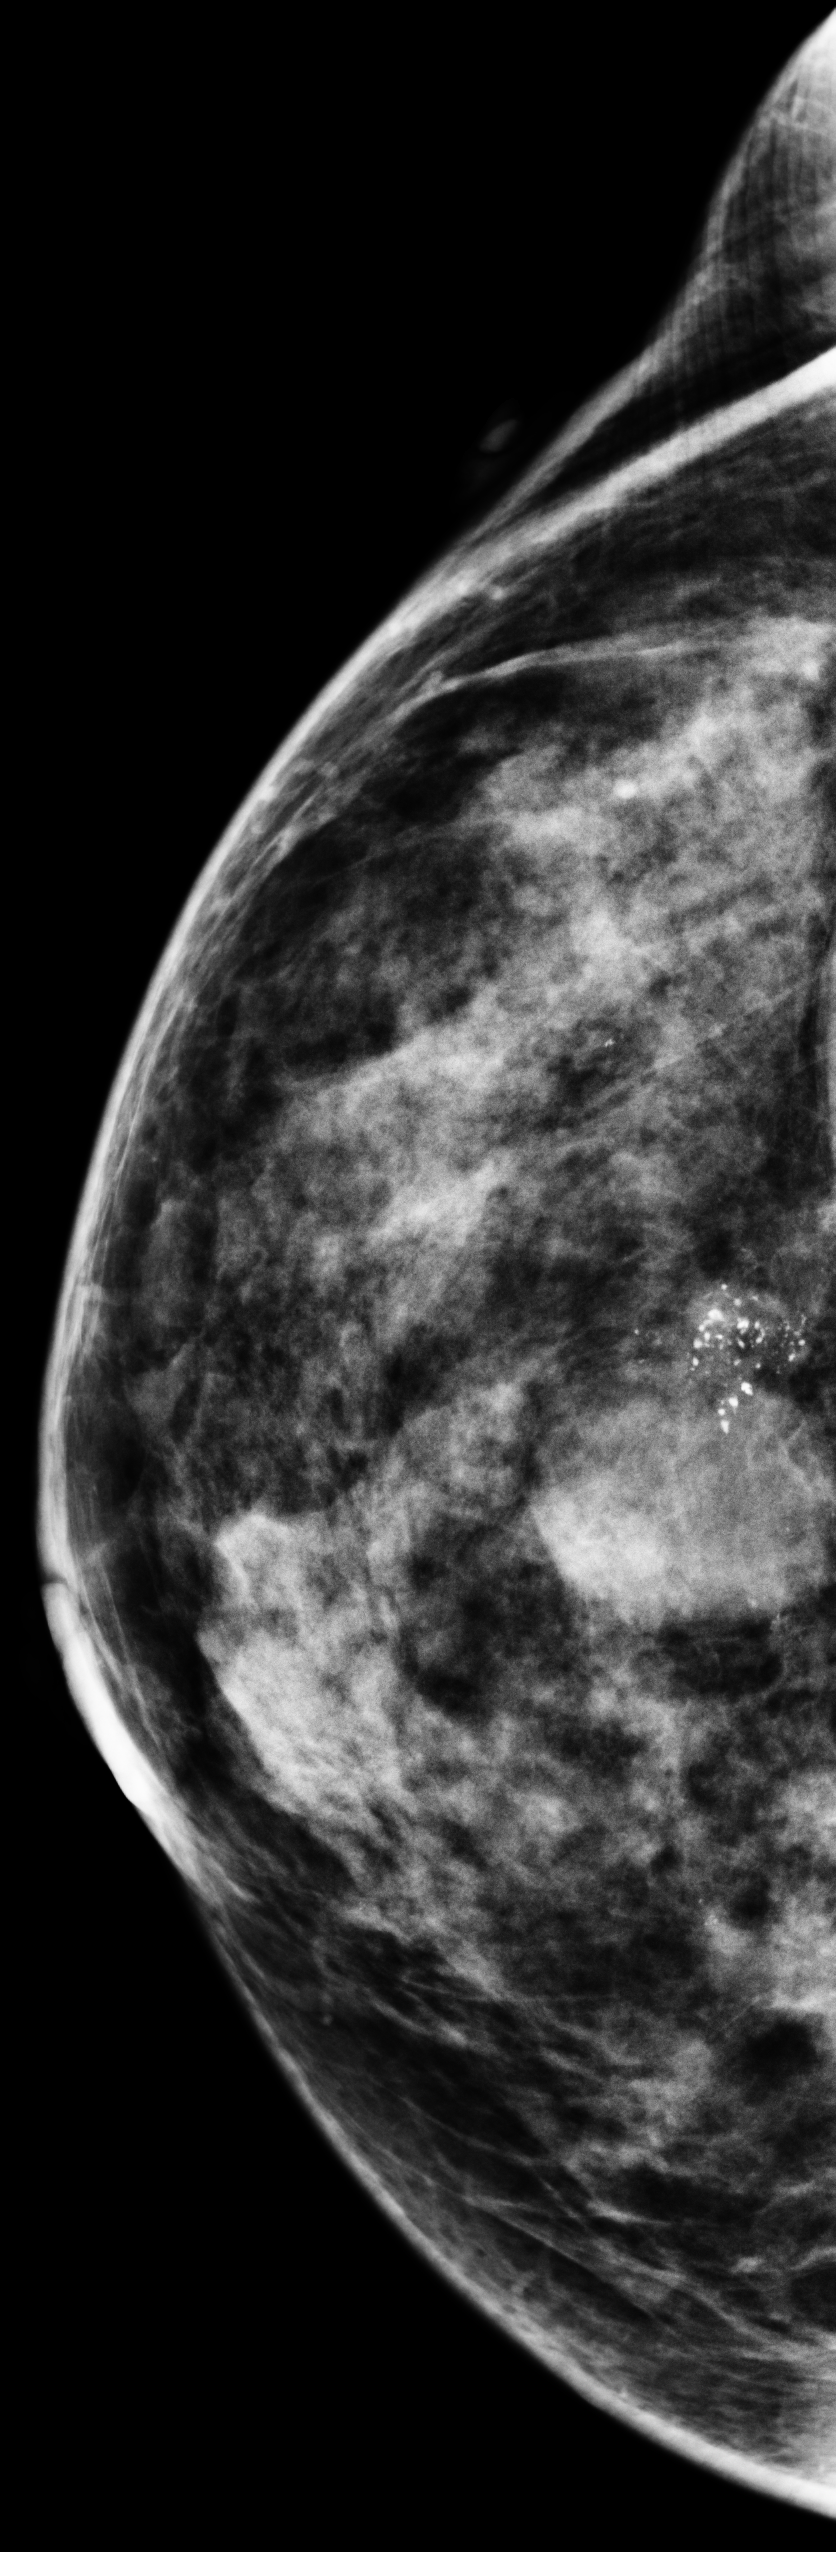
Right CC mammogram.
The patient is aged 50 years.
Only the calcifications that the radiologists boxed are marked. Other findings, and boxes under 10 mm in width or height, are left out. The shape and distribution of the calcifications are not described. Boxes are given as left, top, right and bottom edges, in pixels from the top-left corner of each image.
The radiologists marked calcifications in image 1: {"left": 540, "top": 1269, "right": 826, "bottom": 1637}.
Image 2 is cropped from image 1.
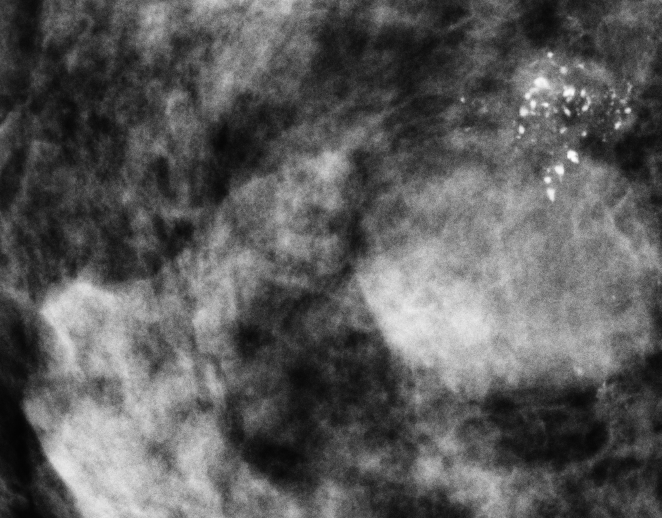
The radiologists marked calcifications in image 2: {"left": 366, "top": 37, "right": 652, "bottom": 405}.